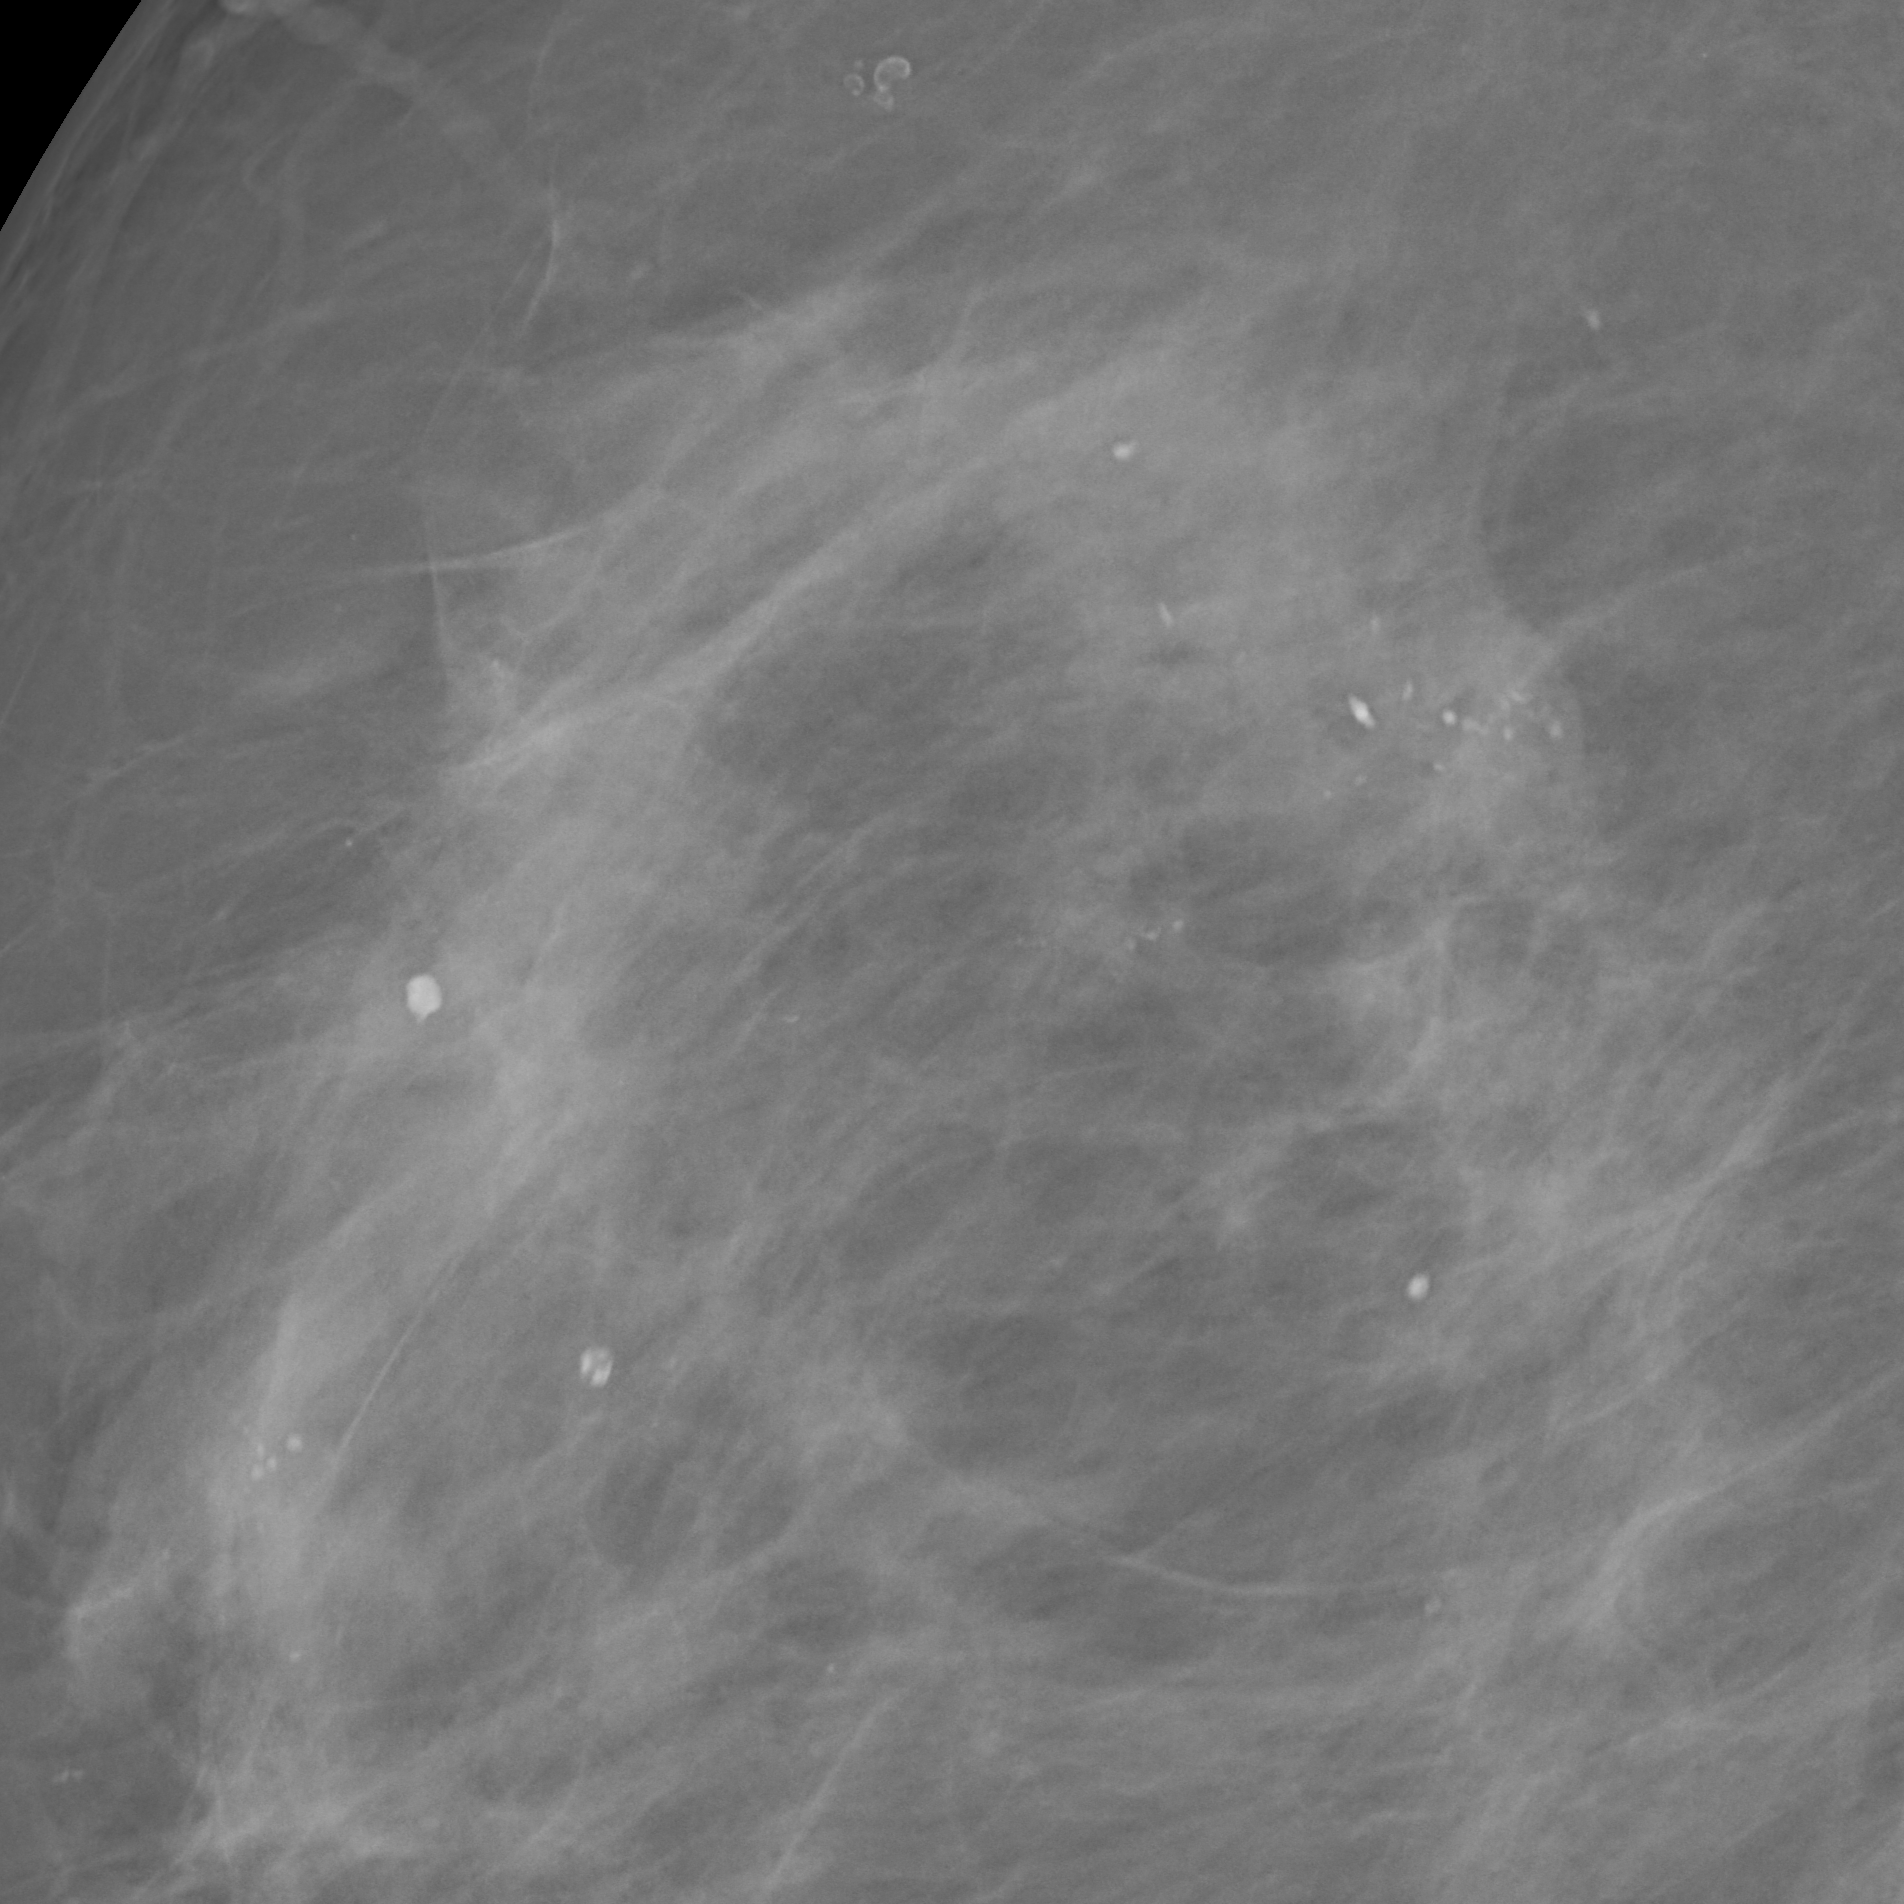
Close-up crop from a mammogram.
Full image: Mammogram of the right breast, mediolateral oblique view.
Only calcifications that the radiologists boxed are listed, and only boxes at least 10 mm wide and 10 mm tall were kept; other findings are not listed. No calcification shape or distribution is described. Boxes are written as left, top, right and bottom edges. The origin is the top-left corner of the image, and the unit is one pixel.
Microcalcifications are marked (one box): (left=1094, top=634, right=1619, bottom=987).